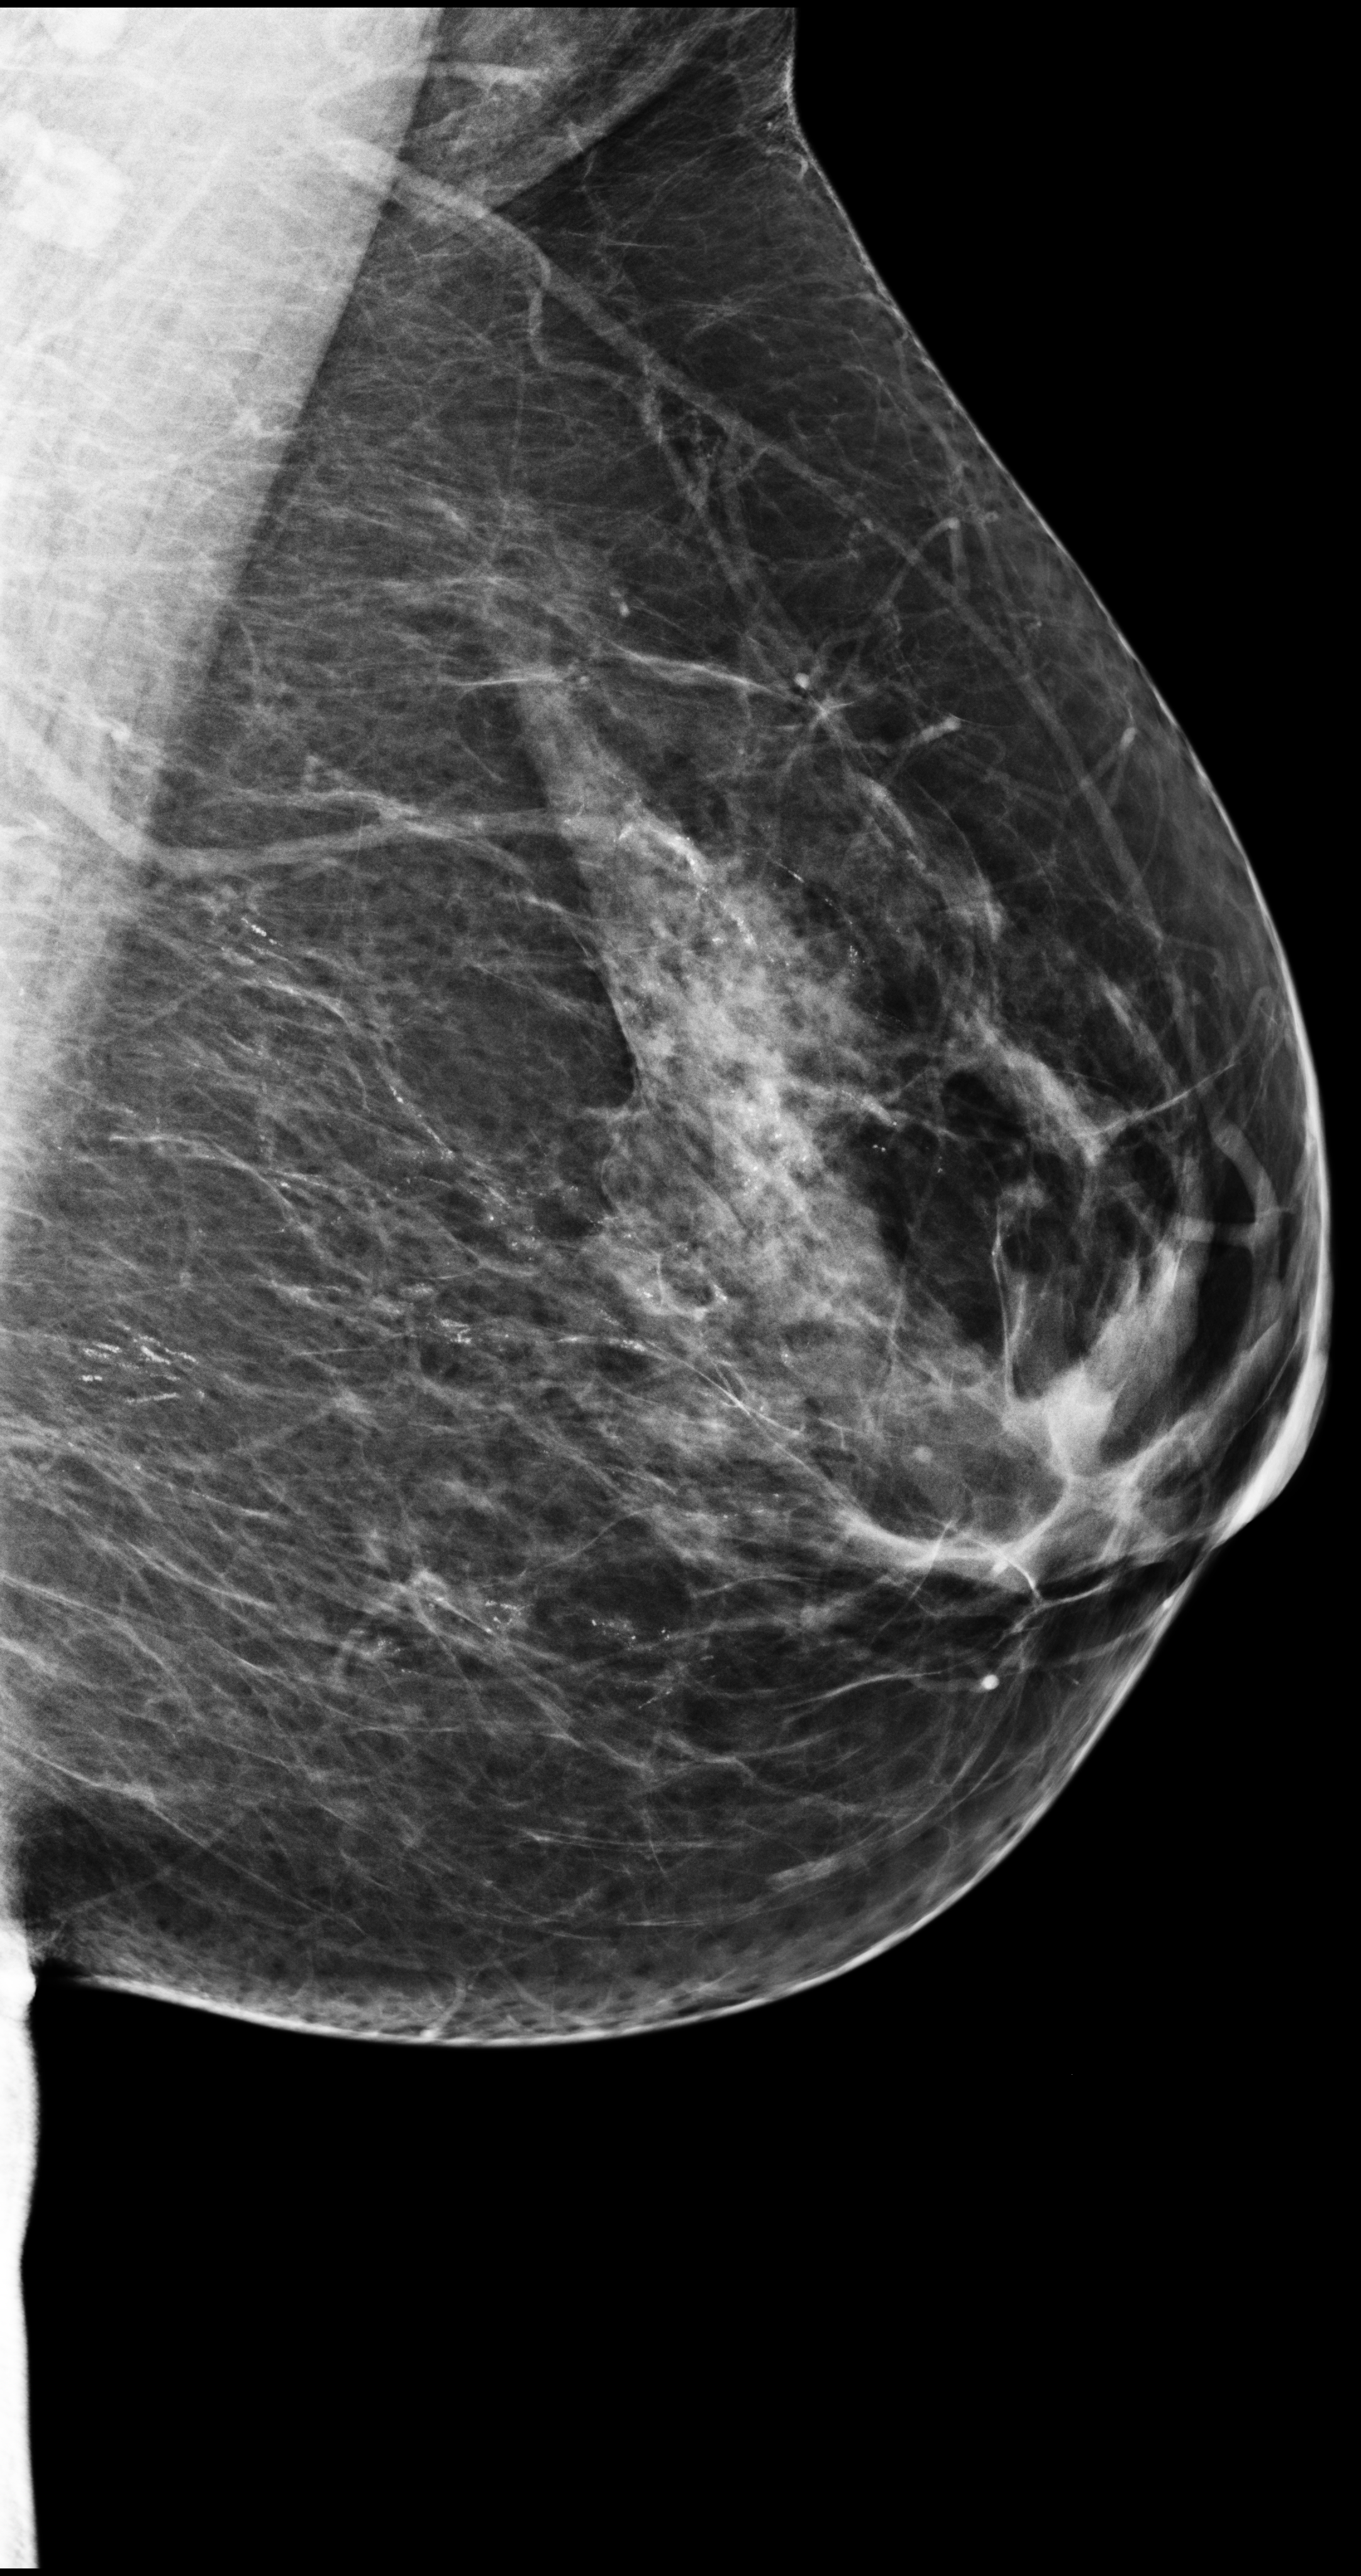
Mediolateral oblique (MLO) view, left breast, digital mammogram.
The image comes from a Hologic system.
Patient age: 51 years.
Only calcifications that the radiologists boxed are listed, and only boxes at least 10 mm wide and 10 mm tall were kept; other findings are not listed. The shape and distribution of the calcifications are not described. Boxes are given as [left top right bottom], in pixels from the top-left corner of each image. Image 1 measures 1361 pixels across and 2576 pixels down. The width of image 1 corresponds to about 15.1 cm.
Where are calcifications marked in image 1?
Calcifications are marked in image 1 (two boxes): [55 1269 228 1489] and [612 766 864 1041].
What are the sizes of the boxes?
The boxes measure about 19 x 25 mm and 28 x 31 mm (width x height).
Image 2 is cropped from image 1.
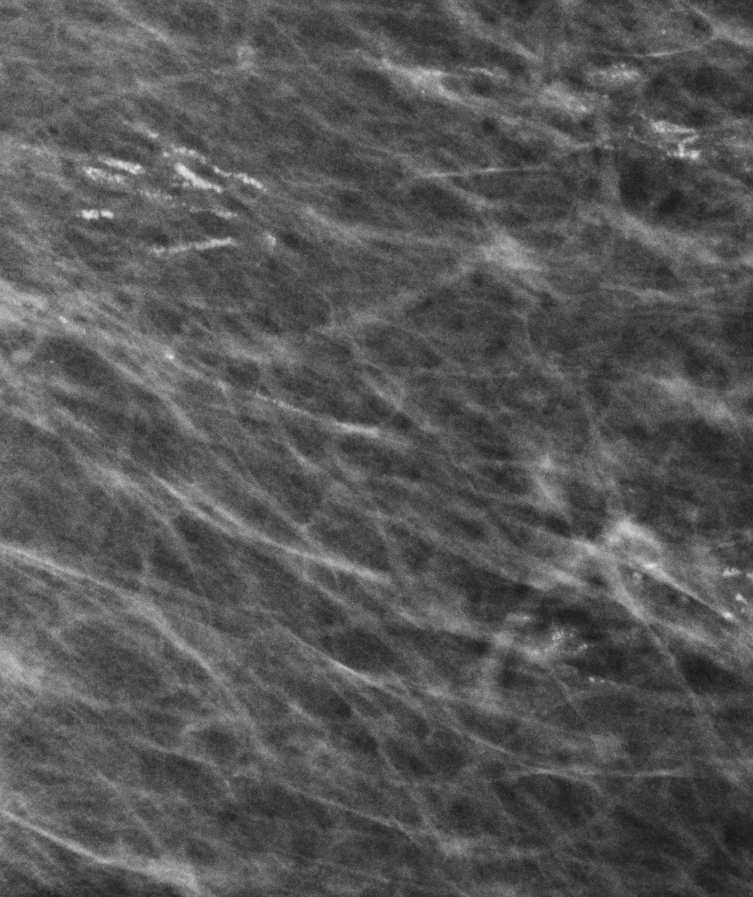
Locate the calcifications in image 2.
Within this crop (image 2) the box around the marked calcifications lies at [38 40 313 391].
Image 2 contains the first of the boxes listed for image 1.
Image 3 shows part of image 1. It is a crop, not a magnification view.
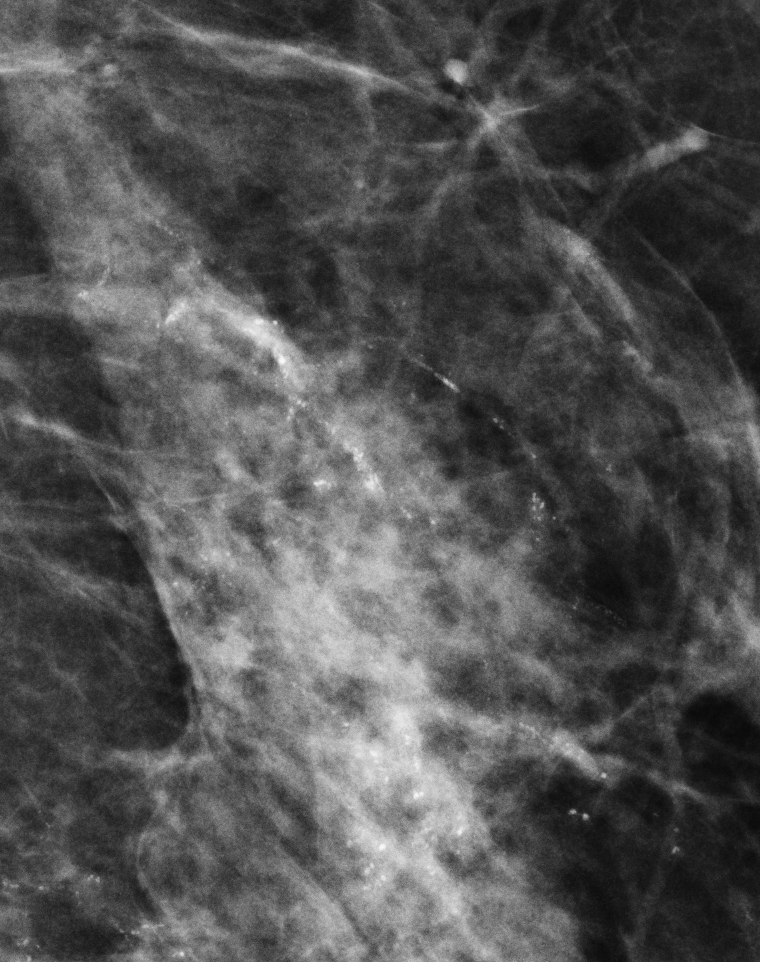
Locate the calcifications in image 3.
Within this crop (image 3) the box around the marked calcifications lies at [154 207 554 645].
Image 3 contains the second of the boxes listed for image 1.